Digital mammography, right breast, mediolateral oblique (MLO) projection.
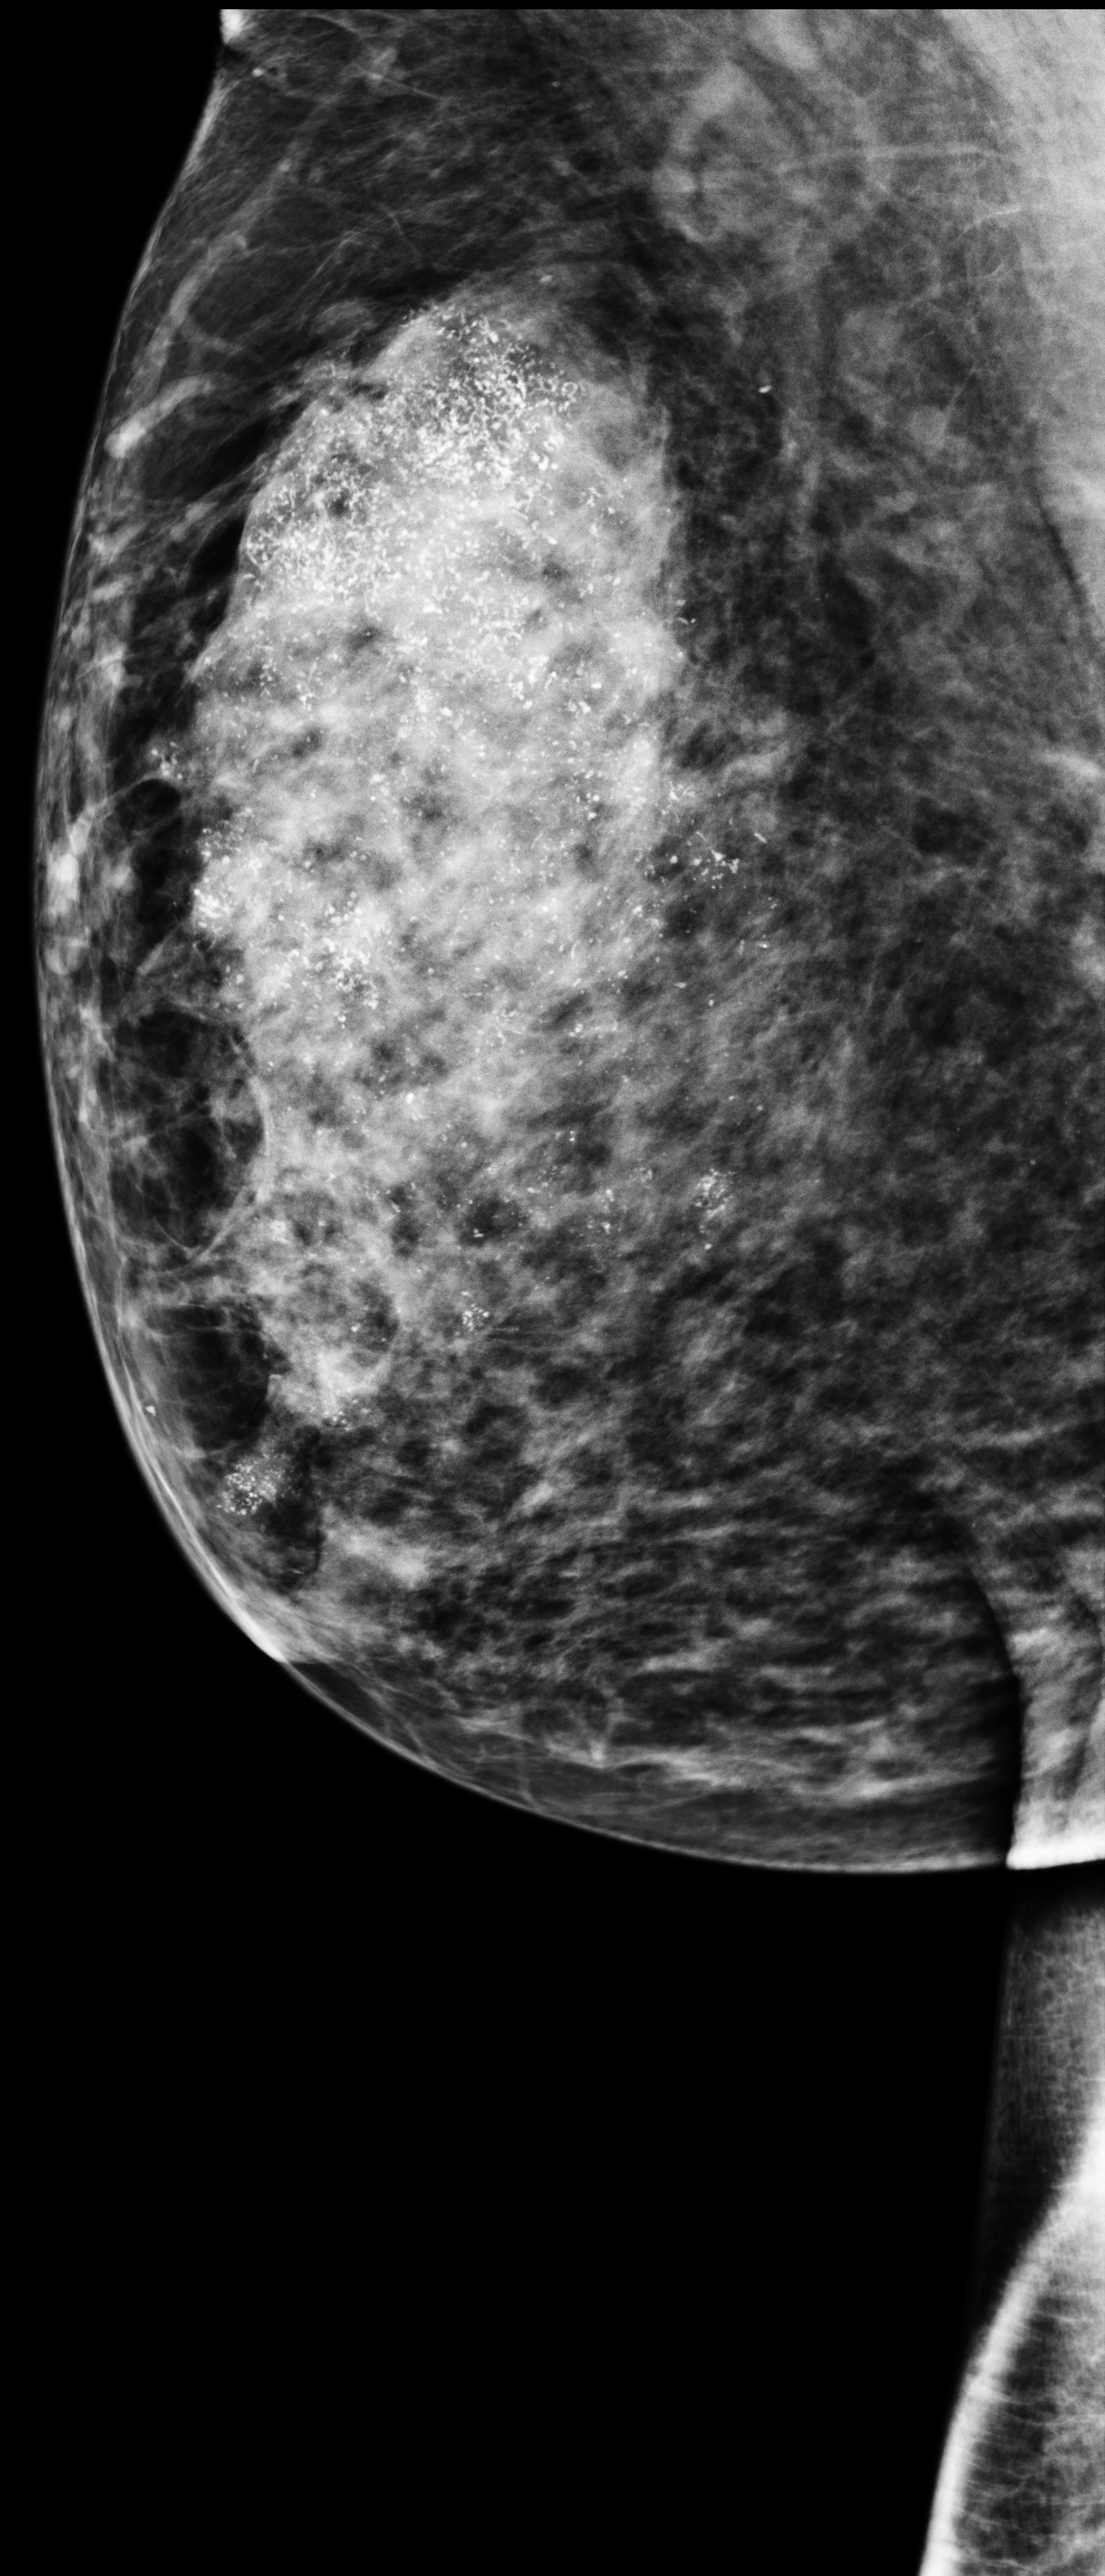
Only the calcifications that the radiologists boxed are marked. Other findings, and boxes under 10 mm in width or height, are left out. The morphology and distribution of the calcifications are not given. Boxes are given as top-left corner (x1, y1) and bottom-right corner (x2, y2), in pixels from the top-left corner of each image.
Marked microcalcifications in image 1: {"x1": 147, "y1": 269, "x2": 795, "y2": 1518}
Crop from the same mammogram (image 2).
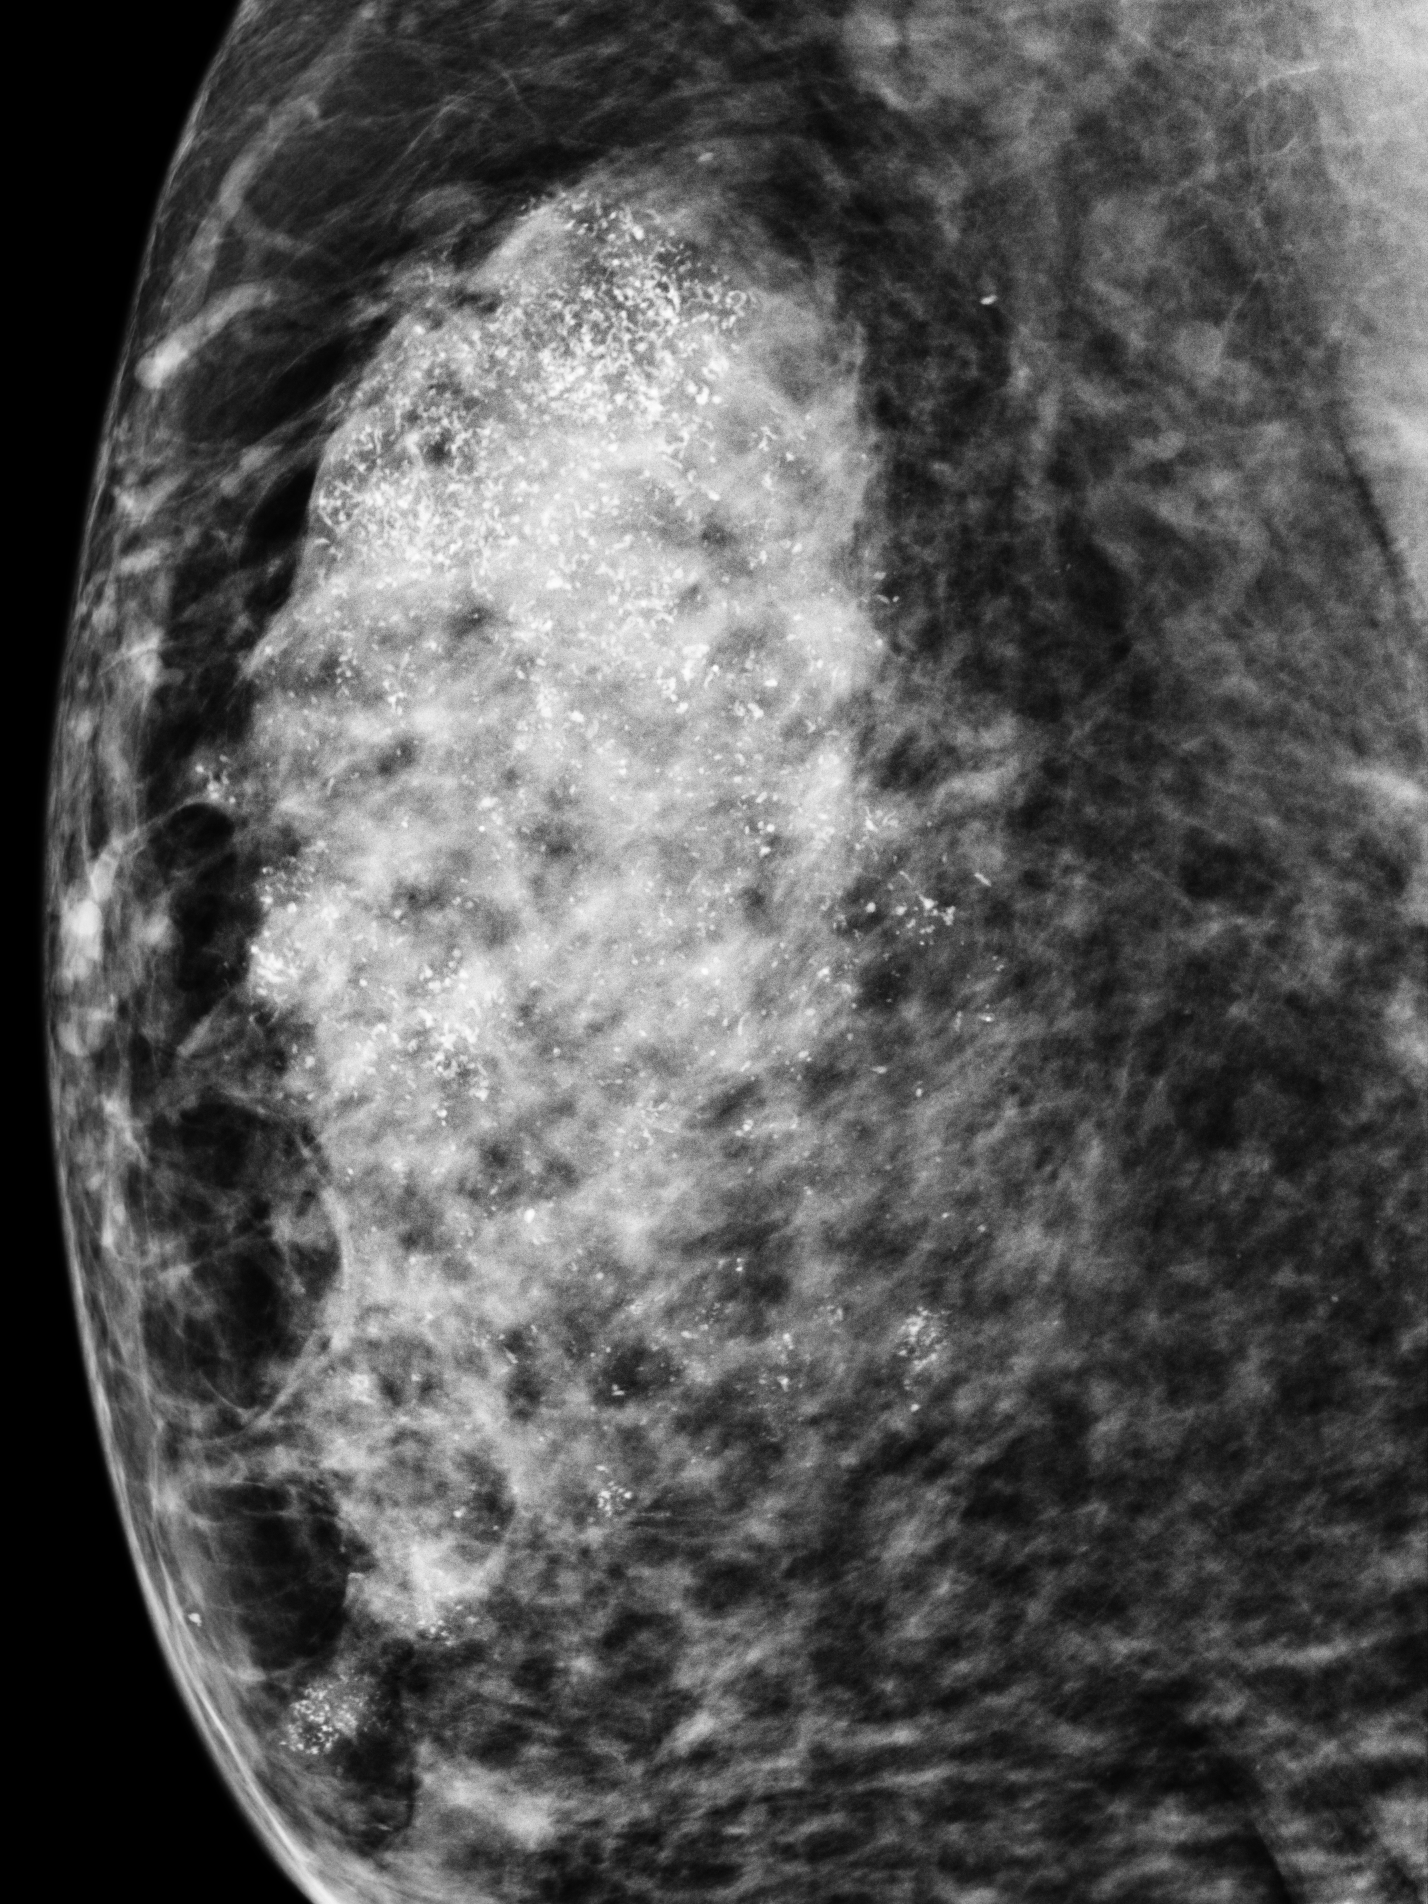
Marked microcalcifications in image 2: {"x1": 190, "y1": 145, "x2": 1028, "y2": 1758}